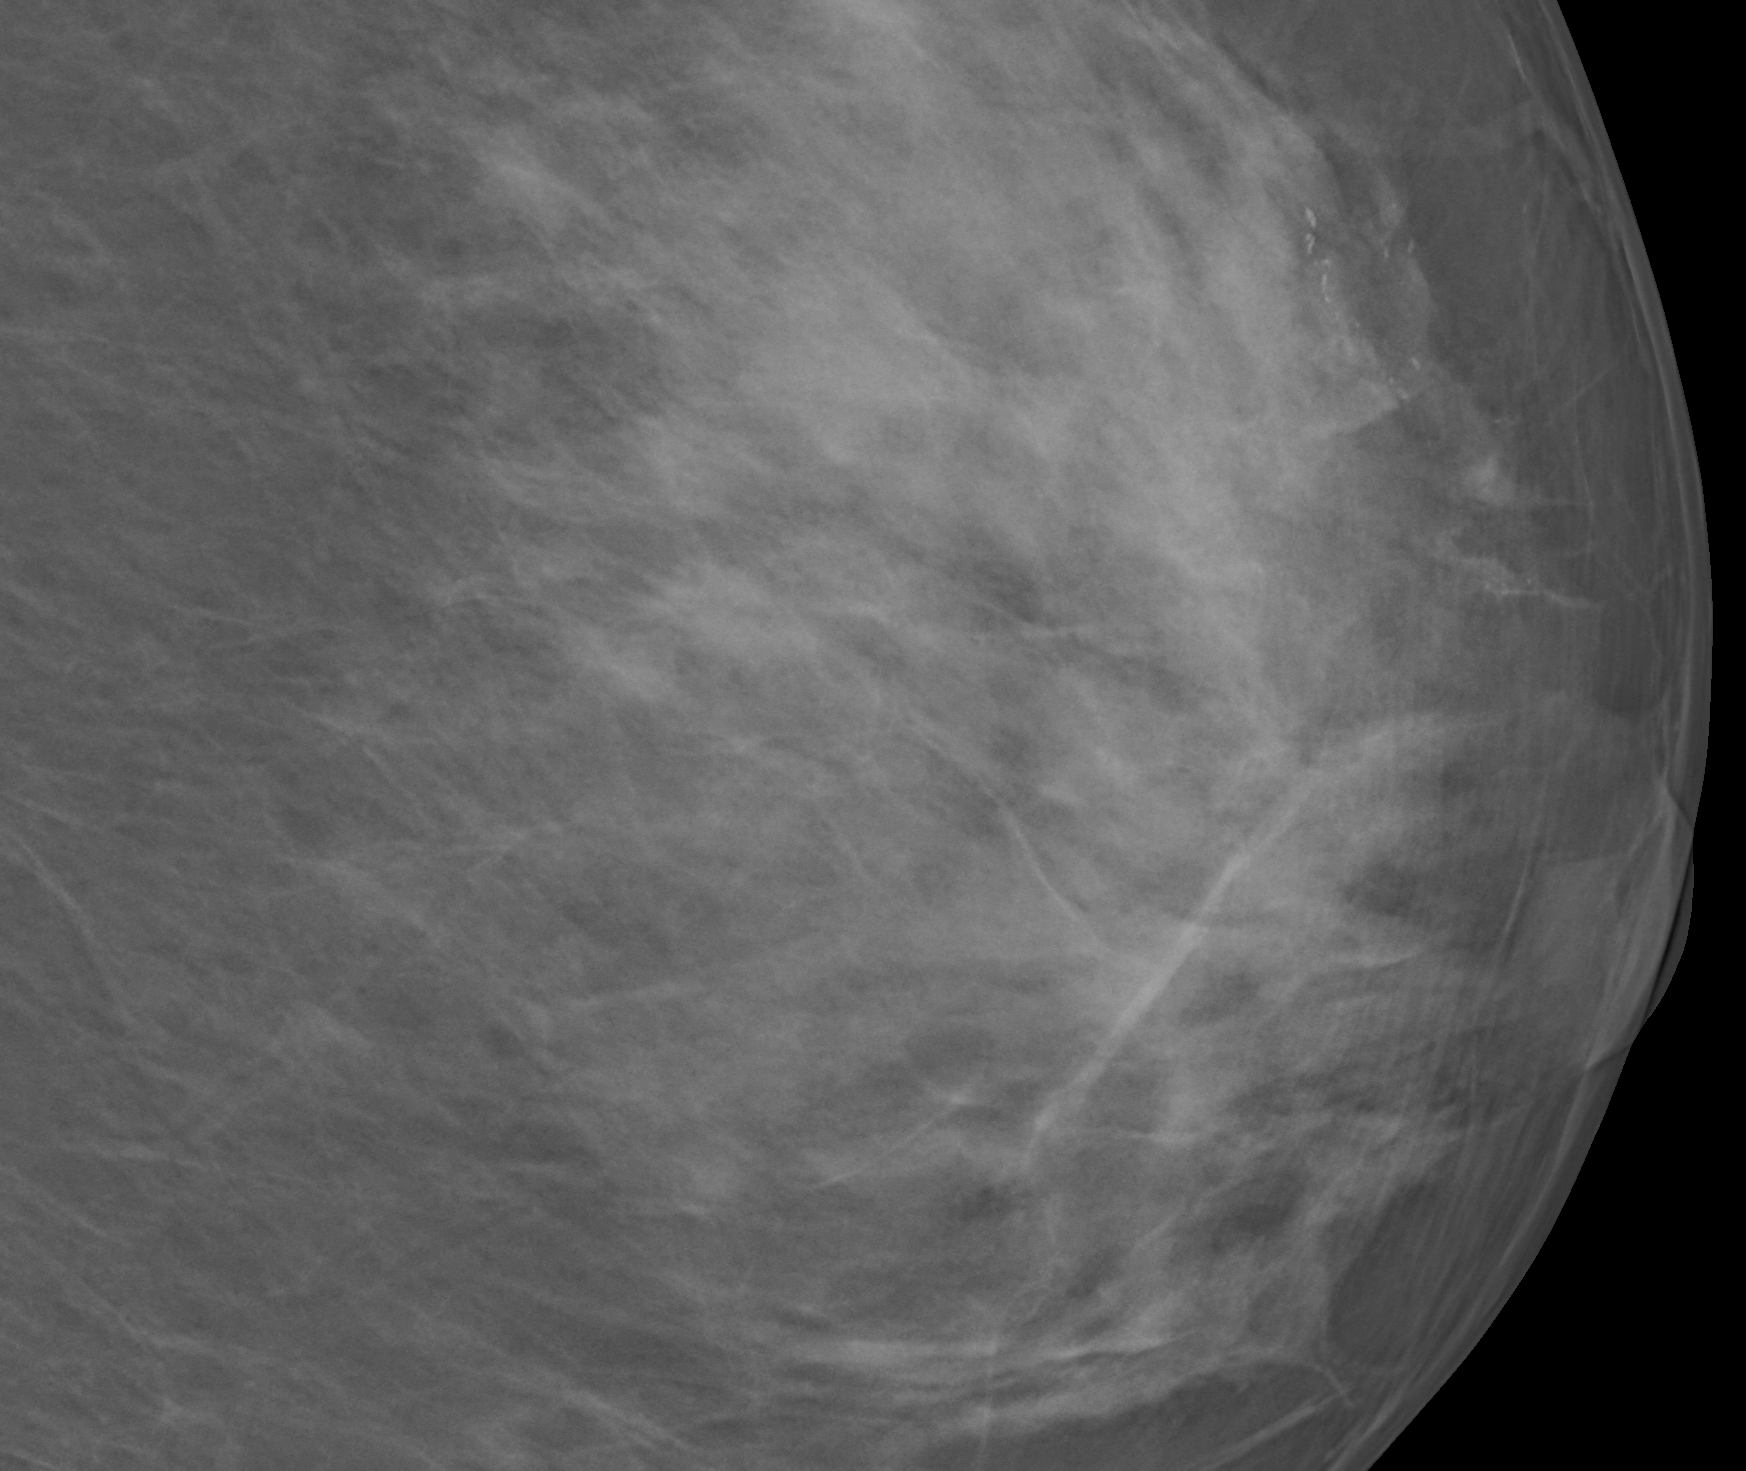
Part of a mammogram, cropped from the full view.
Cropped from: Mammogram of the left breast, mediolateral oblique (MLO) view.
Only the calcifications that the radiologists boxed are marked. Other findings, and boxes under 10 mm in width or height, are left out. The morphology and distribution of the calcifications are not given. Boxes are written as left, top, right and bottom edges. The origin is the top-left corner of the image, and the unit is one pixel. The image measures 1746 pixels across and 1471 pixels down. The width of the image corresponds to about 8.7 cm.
In the image, one box marks microcalcifications, at {"left": 1240, "top": 179, "right": 1619, "bottom": 647}.
Size of the box: about 19 x 23 mm (width x height).